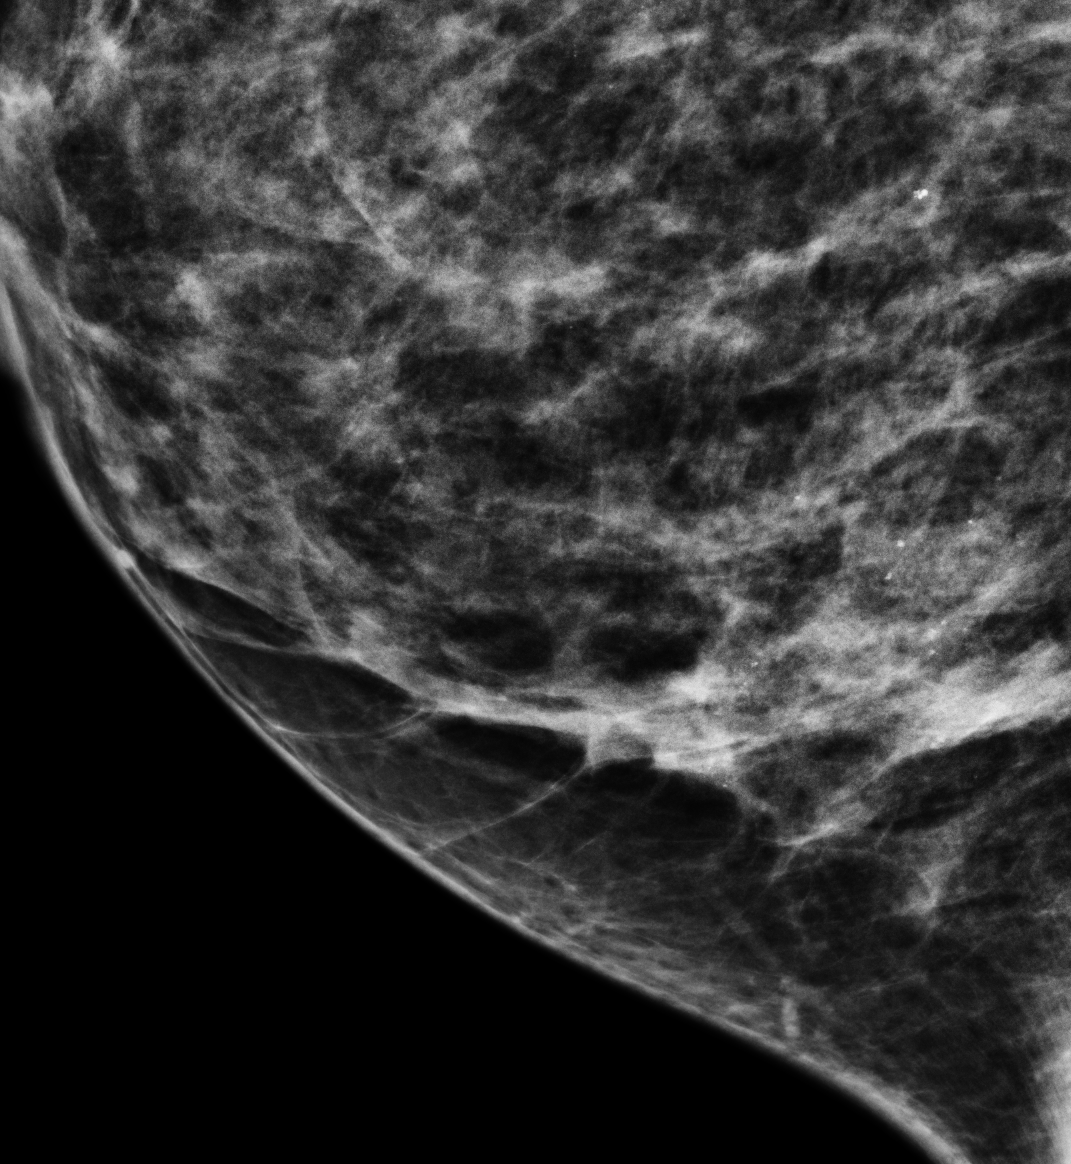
Cropped detail of a digital mammogram.
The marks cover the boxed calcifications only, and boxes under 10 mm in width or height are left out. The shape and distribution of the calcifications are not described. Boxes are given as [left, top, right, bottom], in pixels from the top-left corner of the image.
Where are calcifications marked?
Marked: calcifications, at [670, 506, 1039, 725].